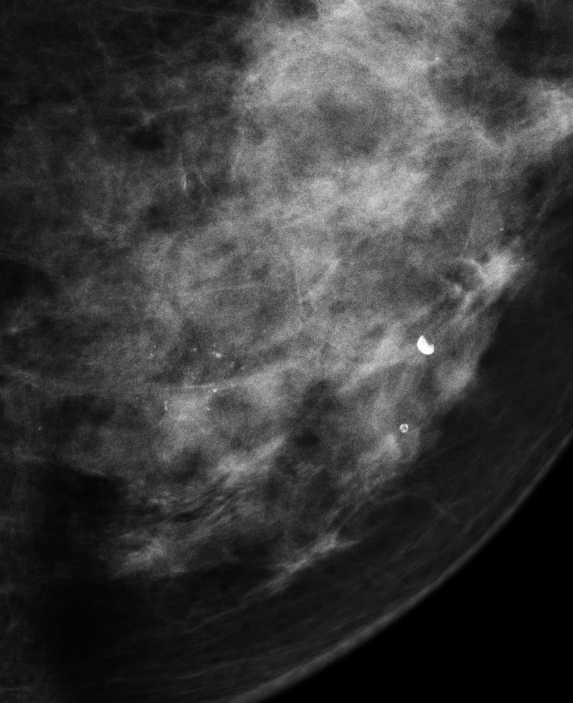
Close-up crop from a mammogram.
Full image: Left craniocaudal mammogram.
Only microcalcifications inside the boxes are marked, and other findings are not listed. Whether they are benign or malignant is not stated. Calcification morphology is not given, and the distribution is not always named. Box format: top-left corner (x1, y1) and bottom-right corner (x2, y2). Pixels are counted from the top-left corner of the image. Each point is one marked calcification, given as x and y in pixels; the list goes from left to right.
{"finding": "microcalcification cluster", "boxes": [{"x1": 107, "y1": 319, "x2": 256, "y2": 445}], "calcification_count": 11, "calcifications": [{"x": 151, "y": 355}, {"x": 154, "y": 346}, {"x": 166, "y": 408}, {"x": 193, "y": 419}, {"x": 194, "y": 349}, {"x": 207, "y": 408}, {"x": 214, "y": 344}, {"x": 214, "y": 390}, {"x": 218, "y": 355}, {"x": 232, "y": 364}, {"x": 242, "y": 368}]}